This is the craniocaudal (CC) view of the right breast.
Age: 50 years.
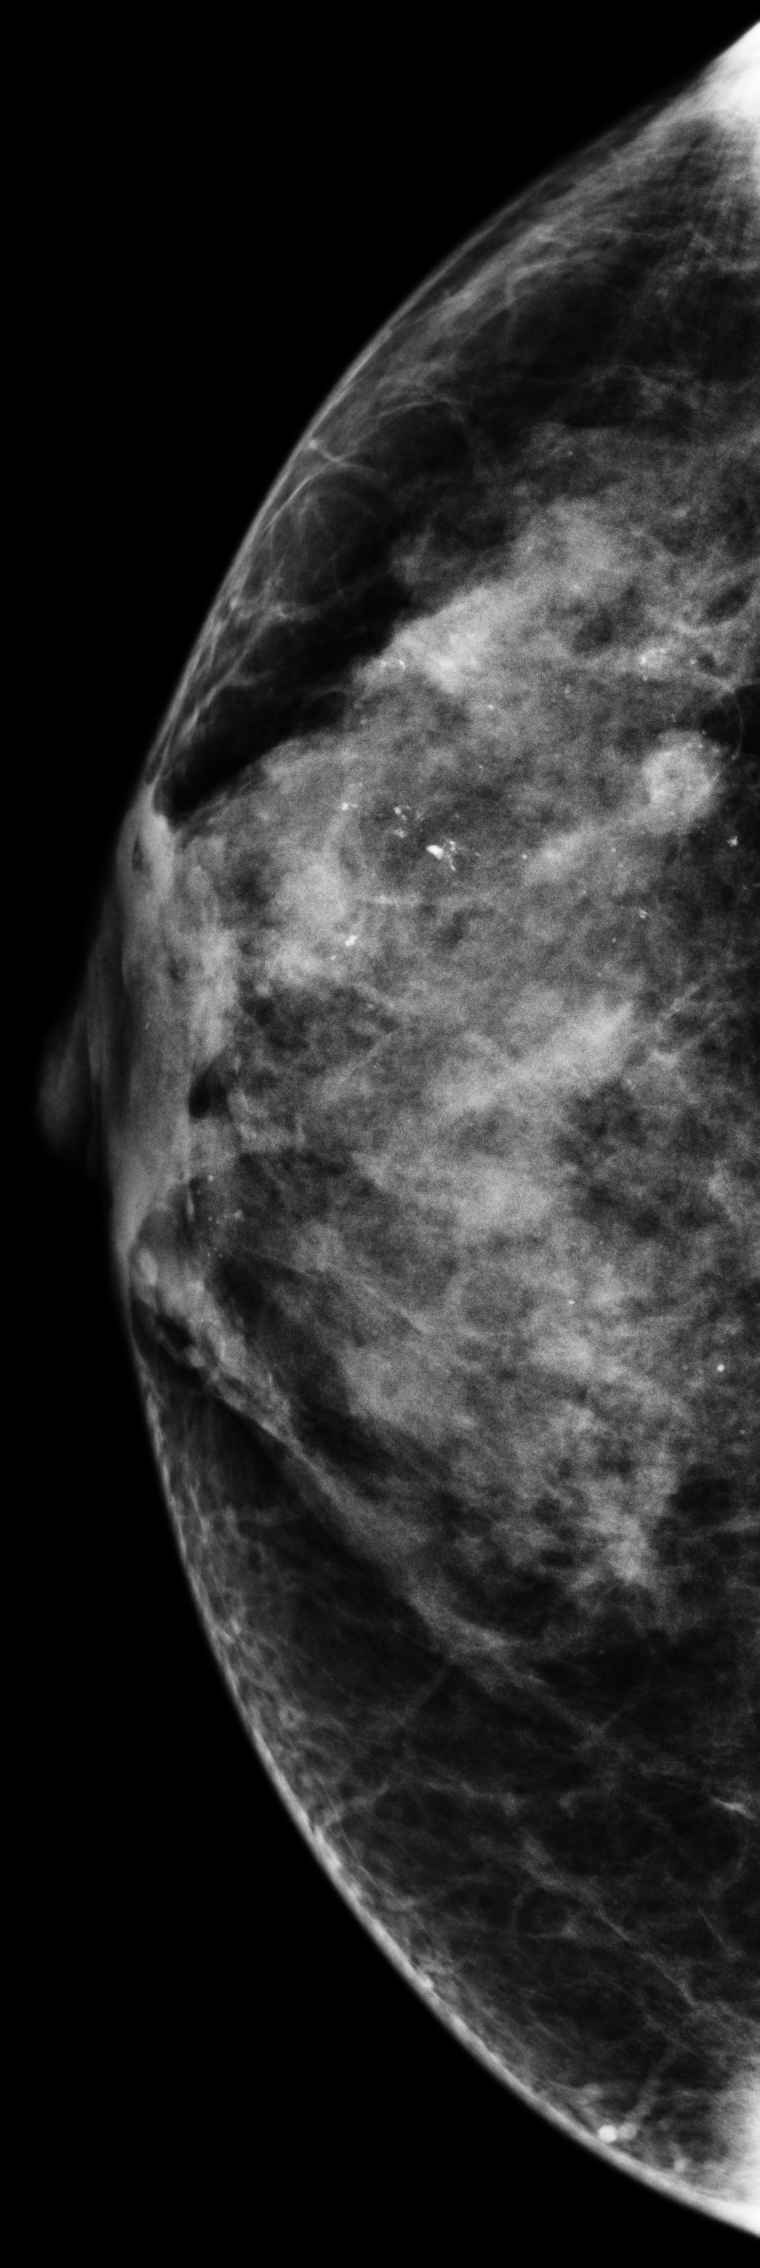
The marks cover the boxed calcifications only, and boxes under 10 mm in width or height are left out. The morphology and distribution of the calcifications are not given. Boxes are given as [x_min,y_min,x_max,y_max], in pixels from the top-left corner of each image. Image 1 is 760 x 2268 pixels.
{"image": 1, "finding": "microcalcifications", "boxes": [[296,581,757,913]]}
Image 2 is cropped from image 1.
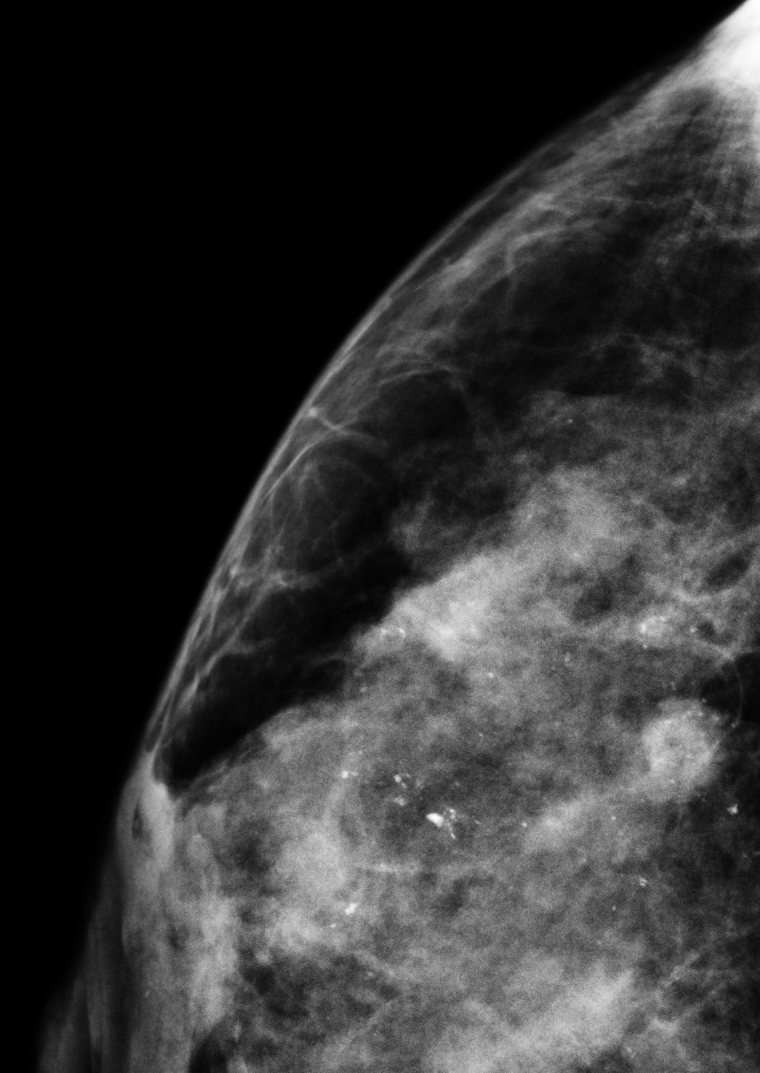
{"image": 2, "finding": "microcalcifications", "boxes": [[296,549,757,881]]}